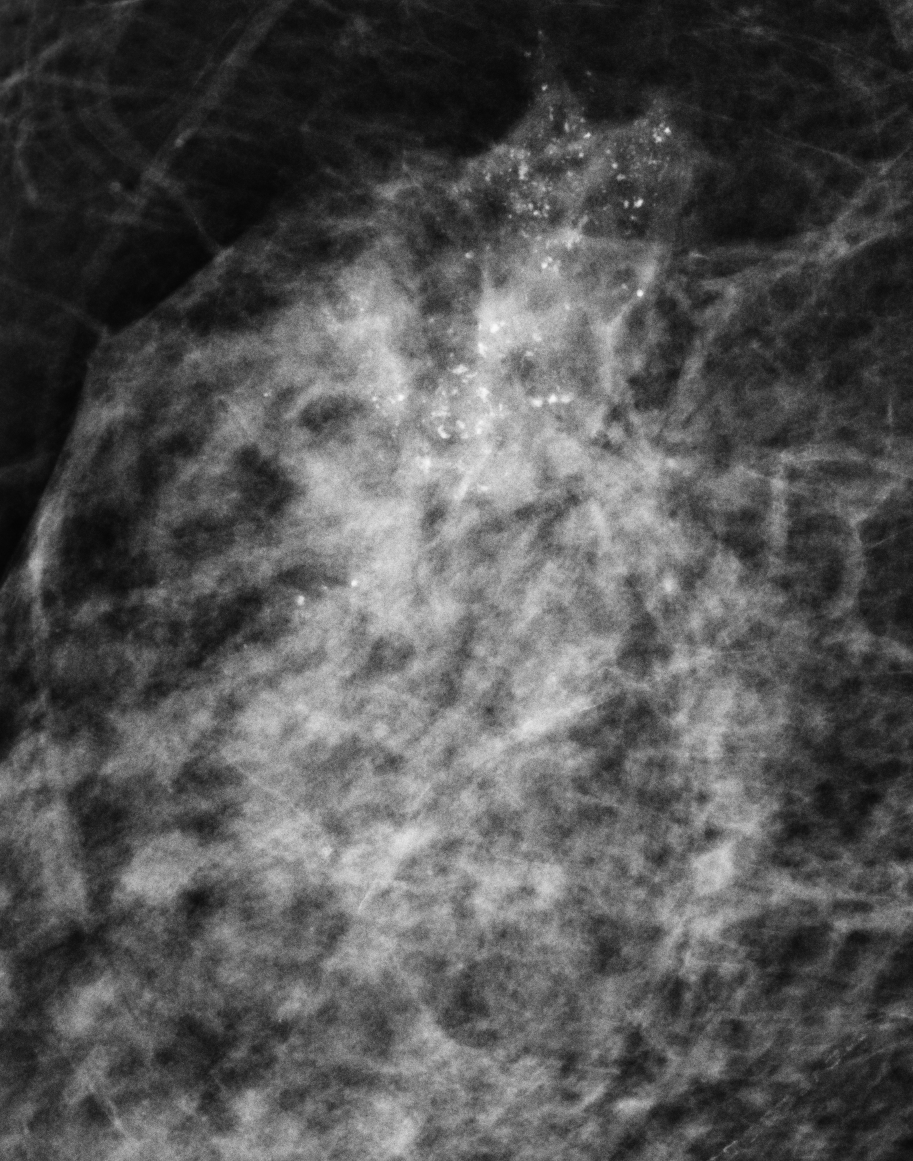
Cropped detail of a digital mammogram.
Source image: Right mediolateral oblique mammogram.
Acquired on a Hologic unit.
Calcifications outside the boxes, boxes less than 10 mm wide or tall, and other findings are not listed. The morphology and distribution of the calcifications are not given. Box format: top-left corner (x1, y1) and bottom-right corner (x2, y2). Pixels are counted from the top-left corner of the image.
In the image, one box marks microcalcifications, at {"x1": 334, "y1": 97, "x2": 728, "y2": 506}.